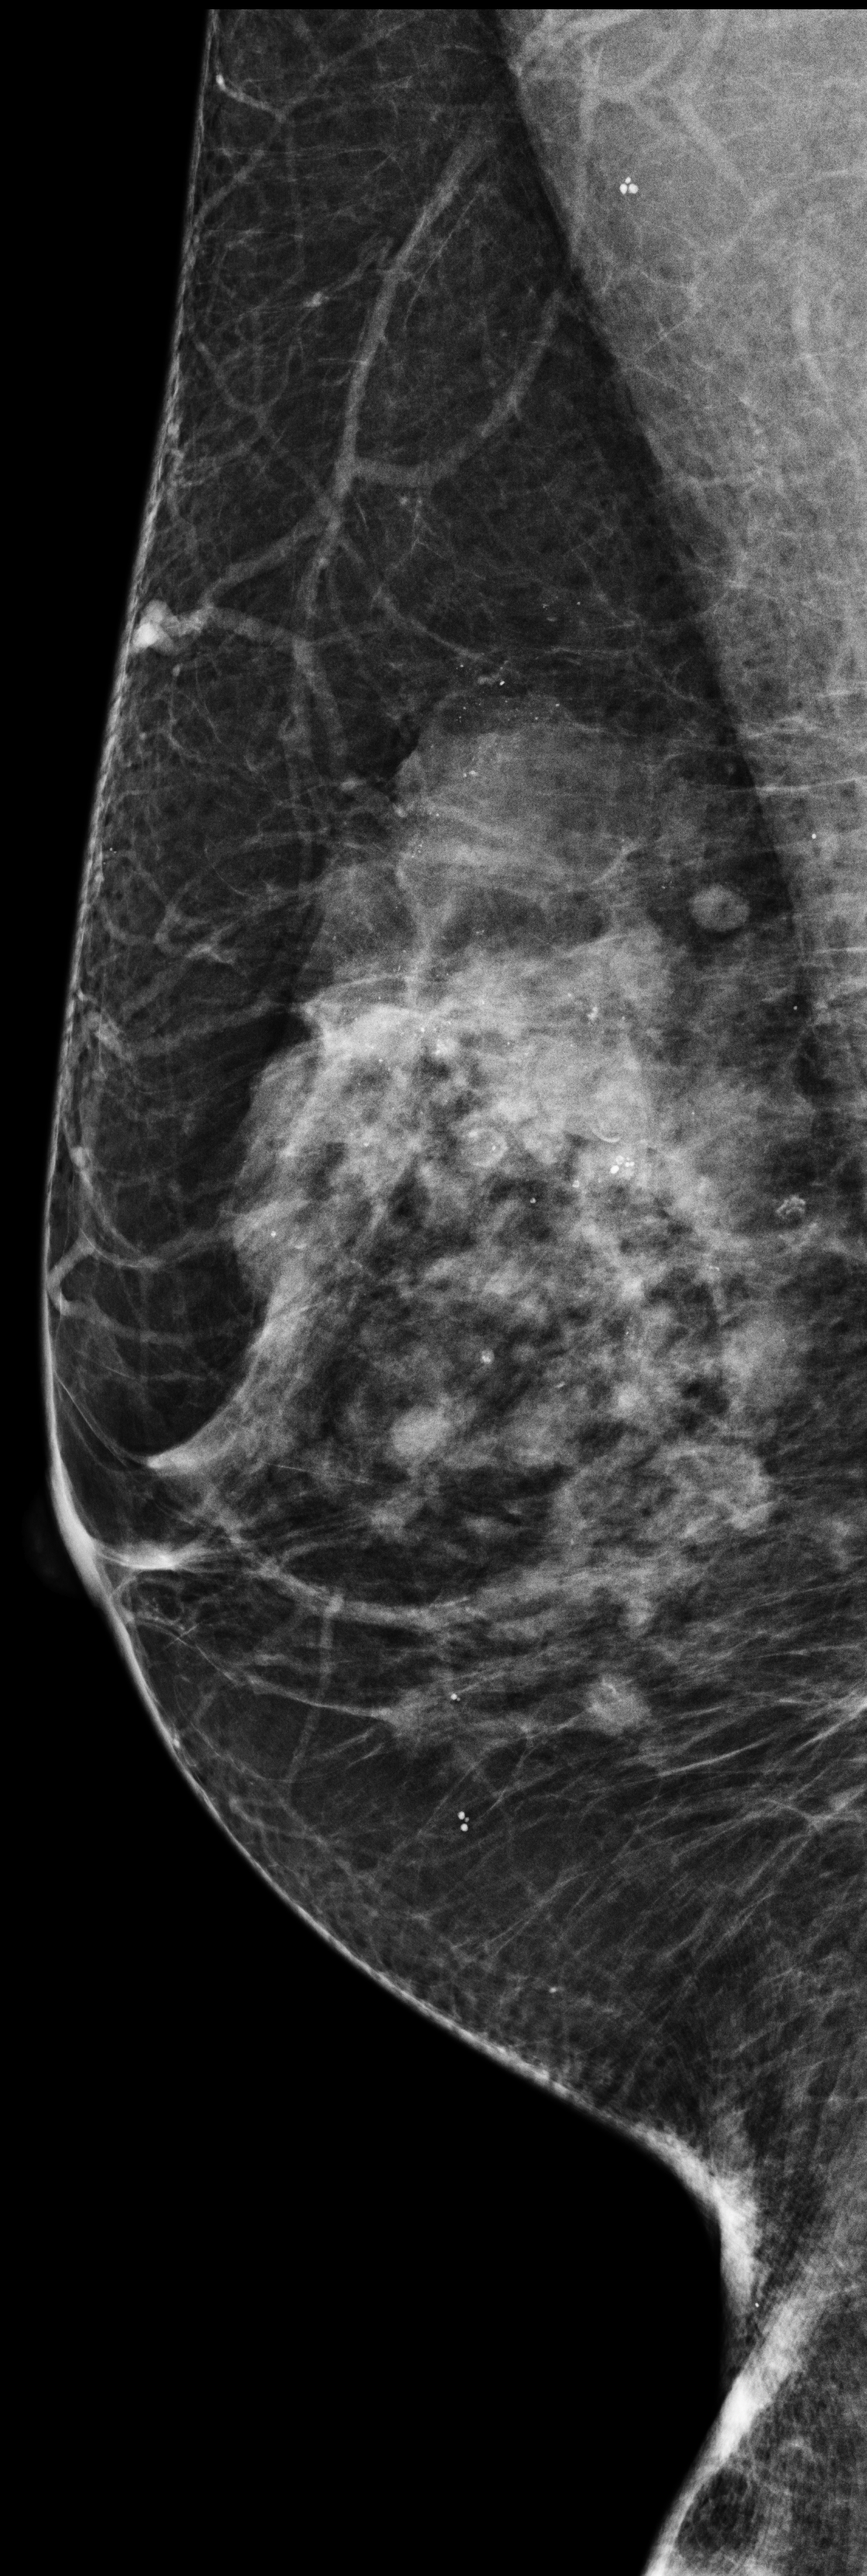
This is the MLO view of the right breast.
The image comes from a Hologic system.
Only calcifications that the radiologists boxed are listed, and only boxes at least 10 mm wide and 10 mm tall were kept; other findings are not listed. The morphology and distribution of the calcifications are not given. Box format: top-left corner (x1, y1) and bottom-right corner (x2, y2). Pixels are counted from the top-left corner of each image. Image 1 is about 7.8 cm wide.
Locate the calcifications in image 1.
The radiologists marked microcalcifications in image 1: {"x1": 387, "y1": 674, "x2": 543, "y2": 1064}.
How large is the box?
Size of the box: about 14 x 35 mm (width x height).
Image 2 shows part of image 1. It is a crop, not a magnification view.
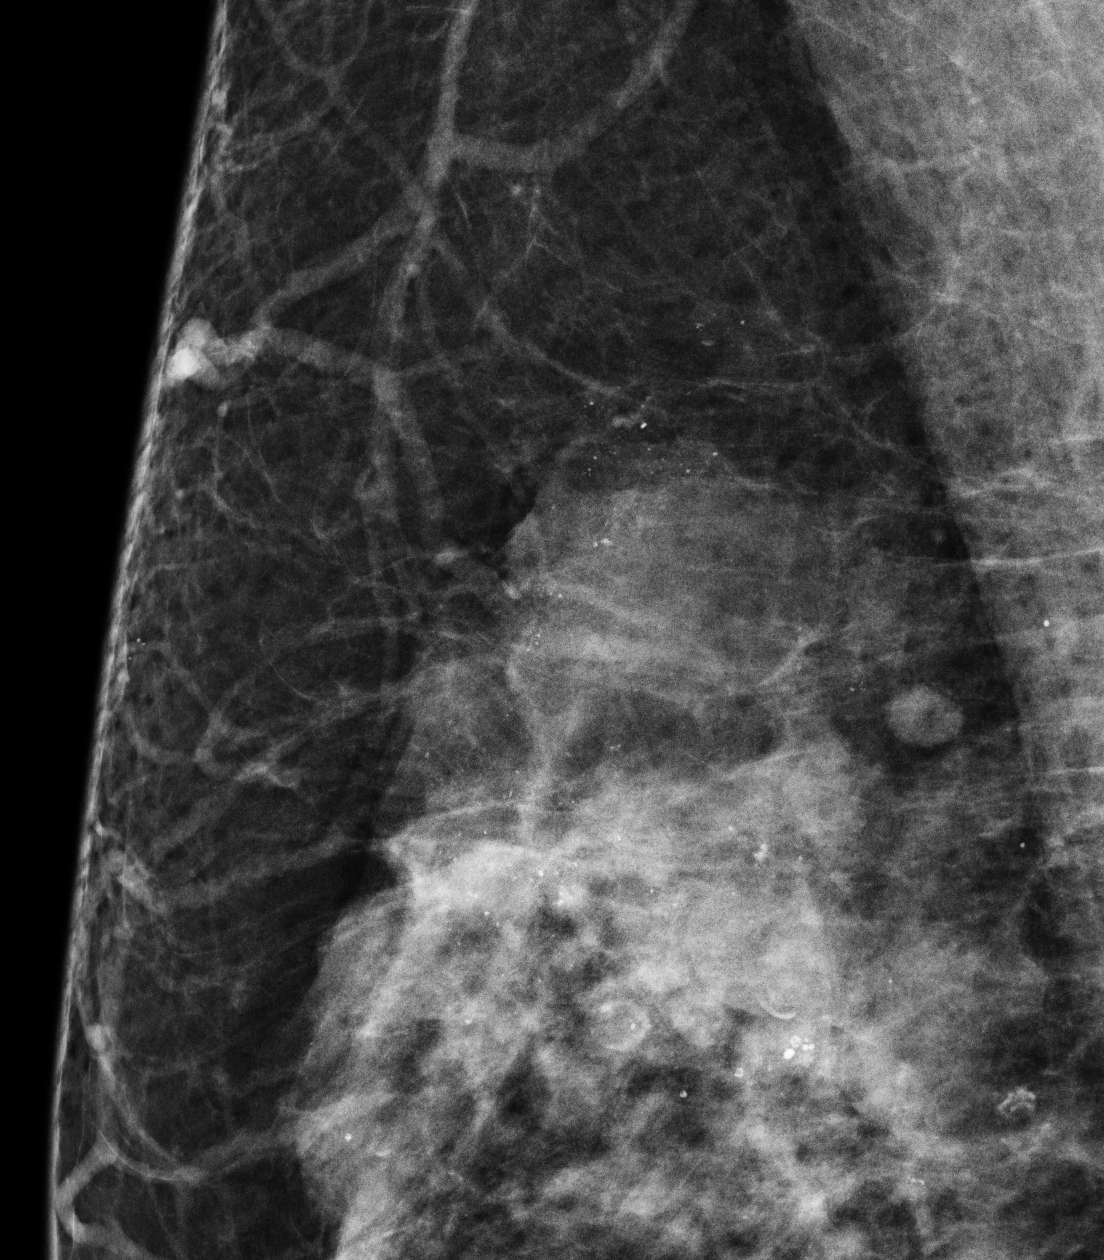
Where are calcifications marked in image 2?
Within this crop (image 2) the box around the marked calcifications lies at {"x1": 495, "y1": 414, "x2": 696, "y2": 918}.